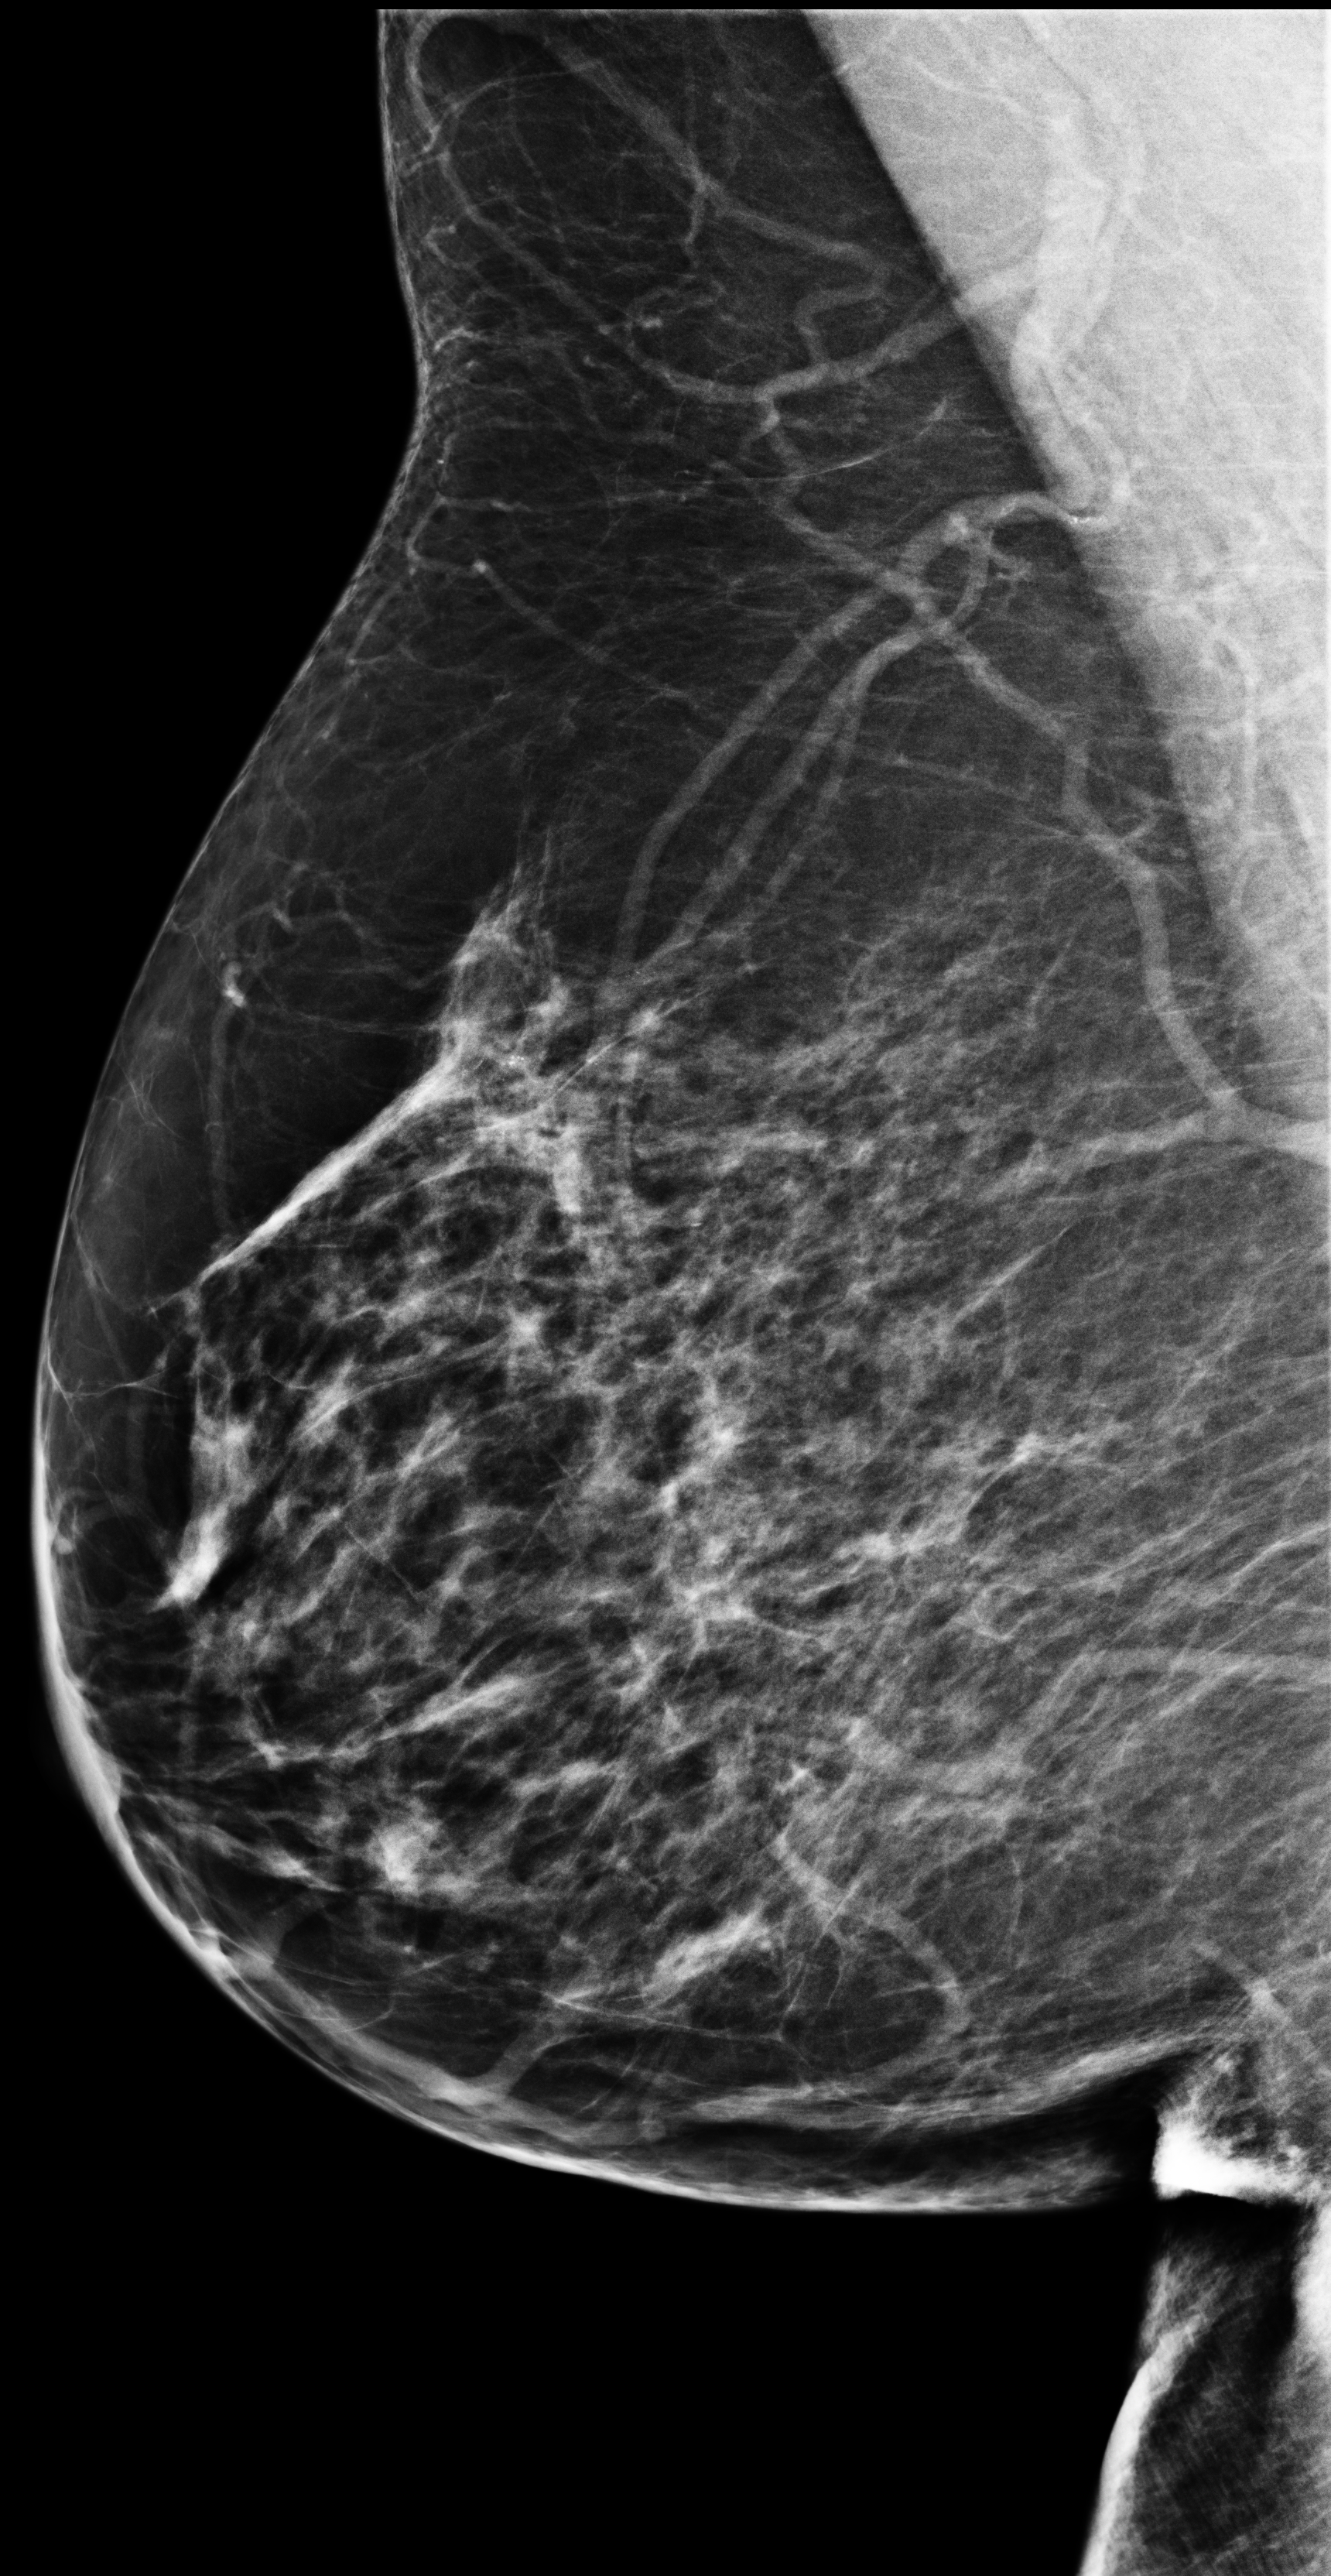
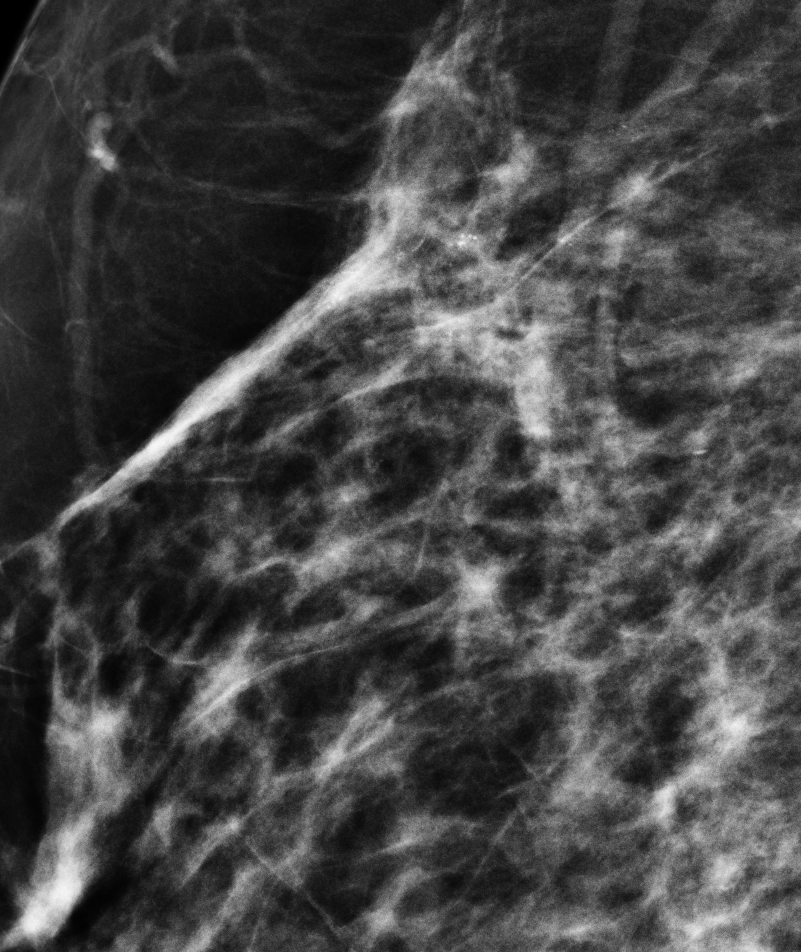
Examination: mammography. Right breast, MLO view.
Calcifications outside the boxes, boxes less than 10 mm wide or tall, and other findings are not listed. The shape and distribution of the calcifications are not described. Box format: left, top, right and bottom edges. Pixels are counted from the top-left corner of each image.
Calcifications are marked in image 1 (one box): (left=383, top=927, right=689, bottom=1172).
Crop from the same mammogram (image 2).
Marked in image 2: calcifications, at (left=295, top=68, right=690, bottom=384).